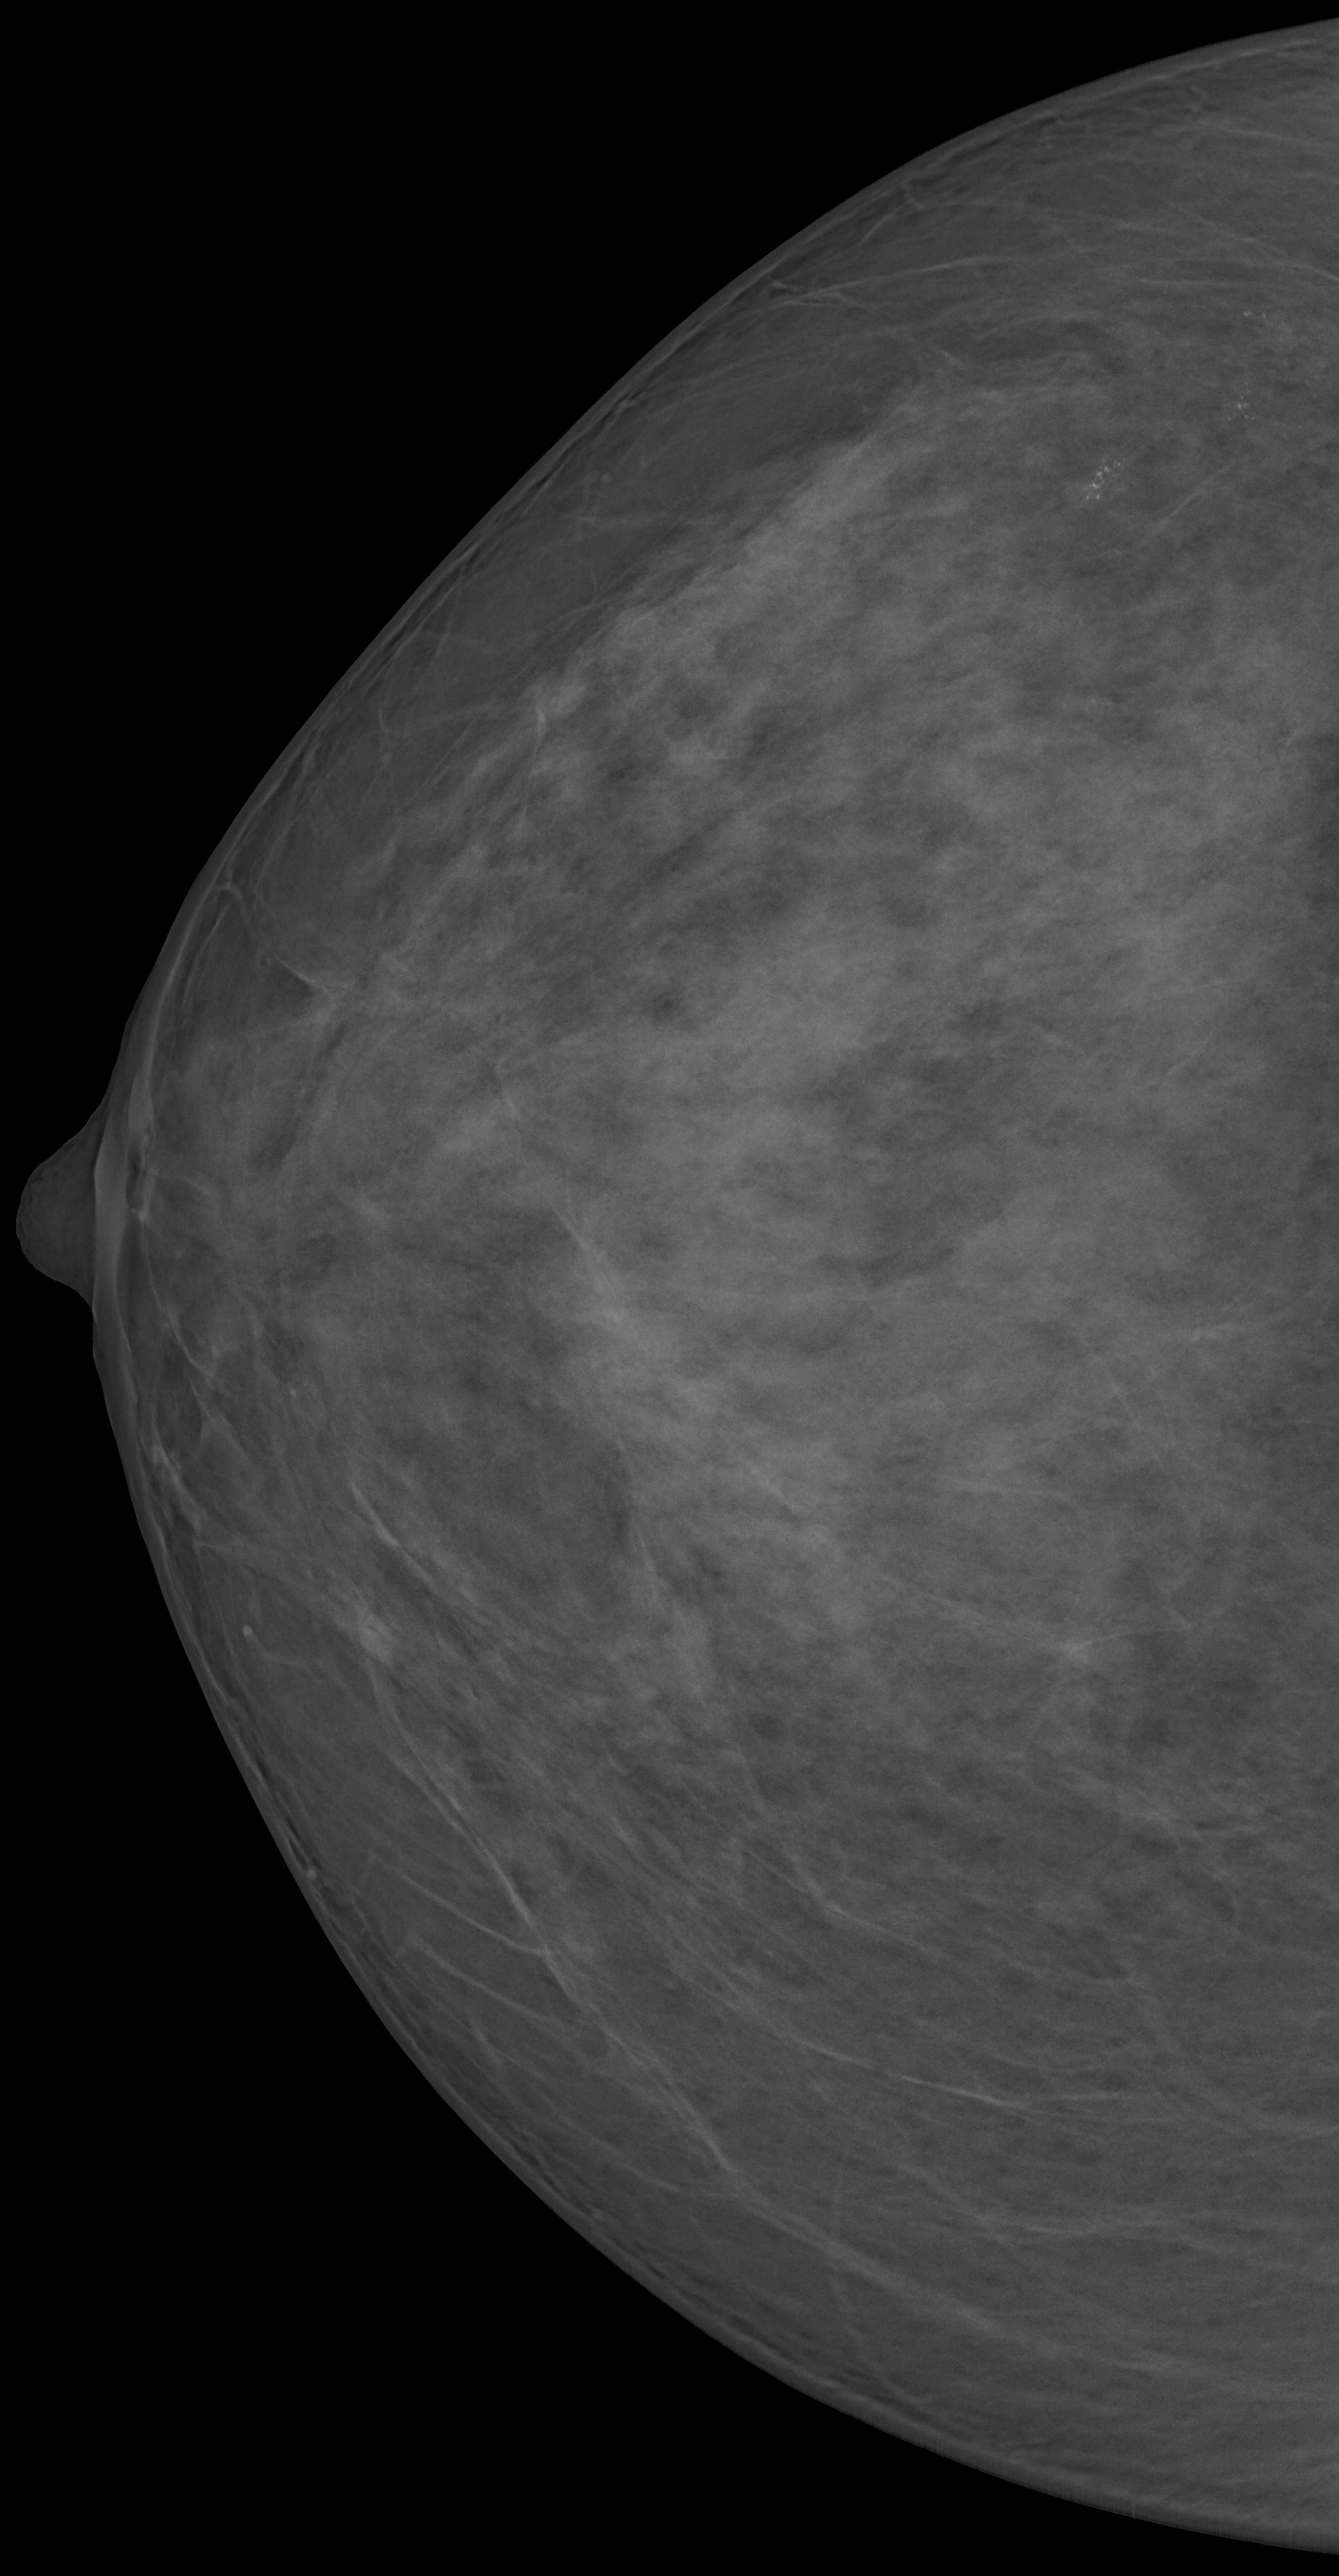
Digital mammography, right breast, CC projection.
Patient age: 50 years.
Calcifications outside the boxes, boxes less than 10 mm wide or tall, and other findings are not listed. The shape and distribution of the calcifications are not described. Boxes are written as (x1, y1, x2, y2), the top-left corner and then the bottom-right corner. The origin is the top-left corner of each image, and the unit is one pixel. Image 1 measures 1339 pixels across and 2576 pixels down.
Marked in image 1: microcalcifications, at (1070, 291, 1330, 525).
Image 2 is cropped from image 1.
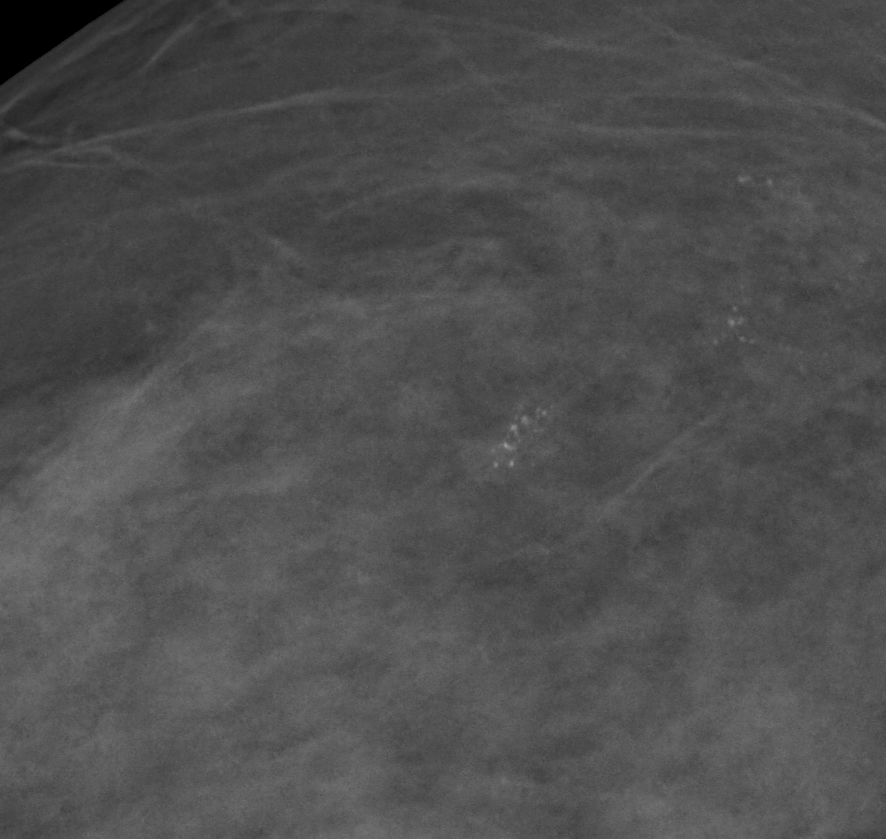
The marked calcifications lie within (468, 144, 872, 507) in image 2.